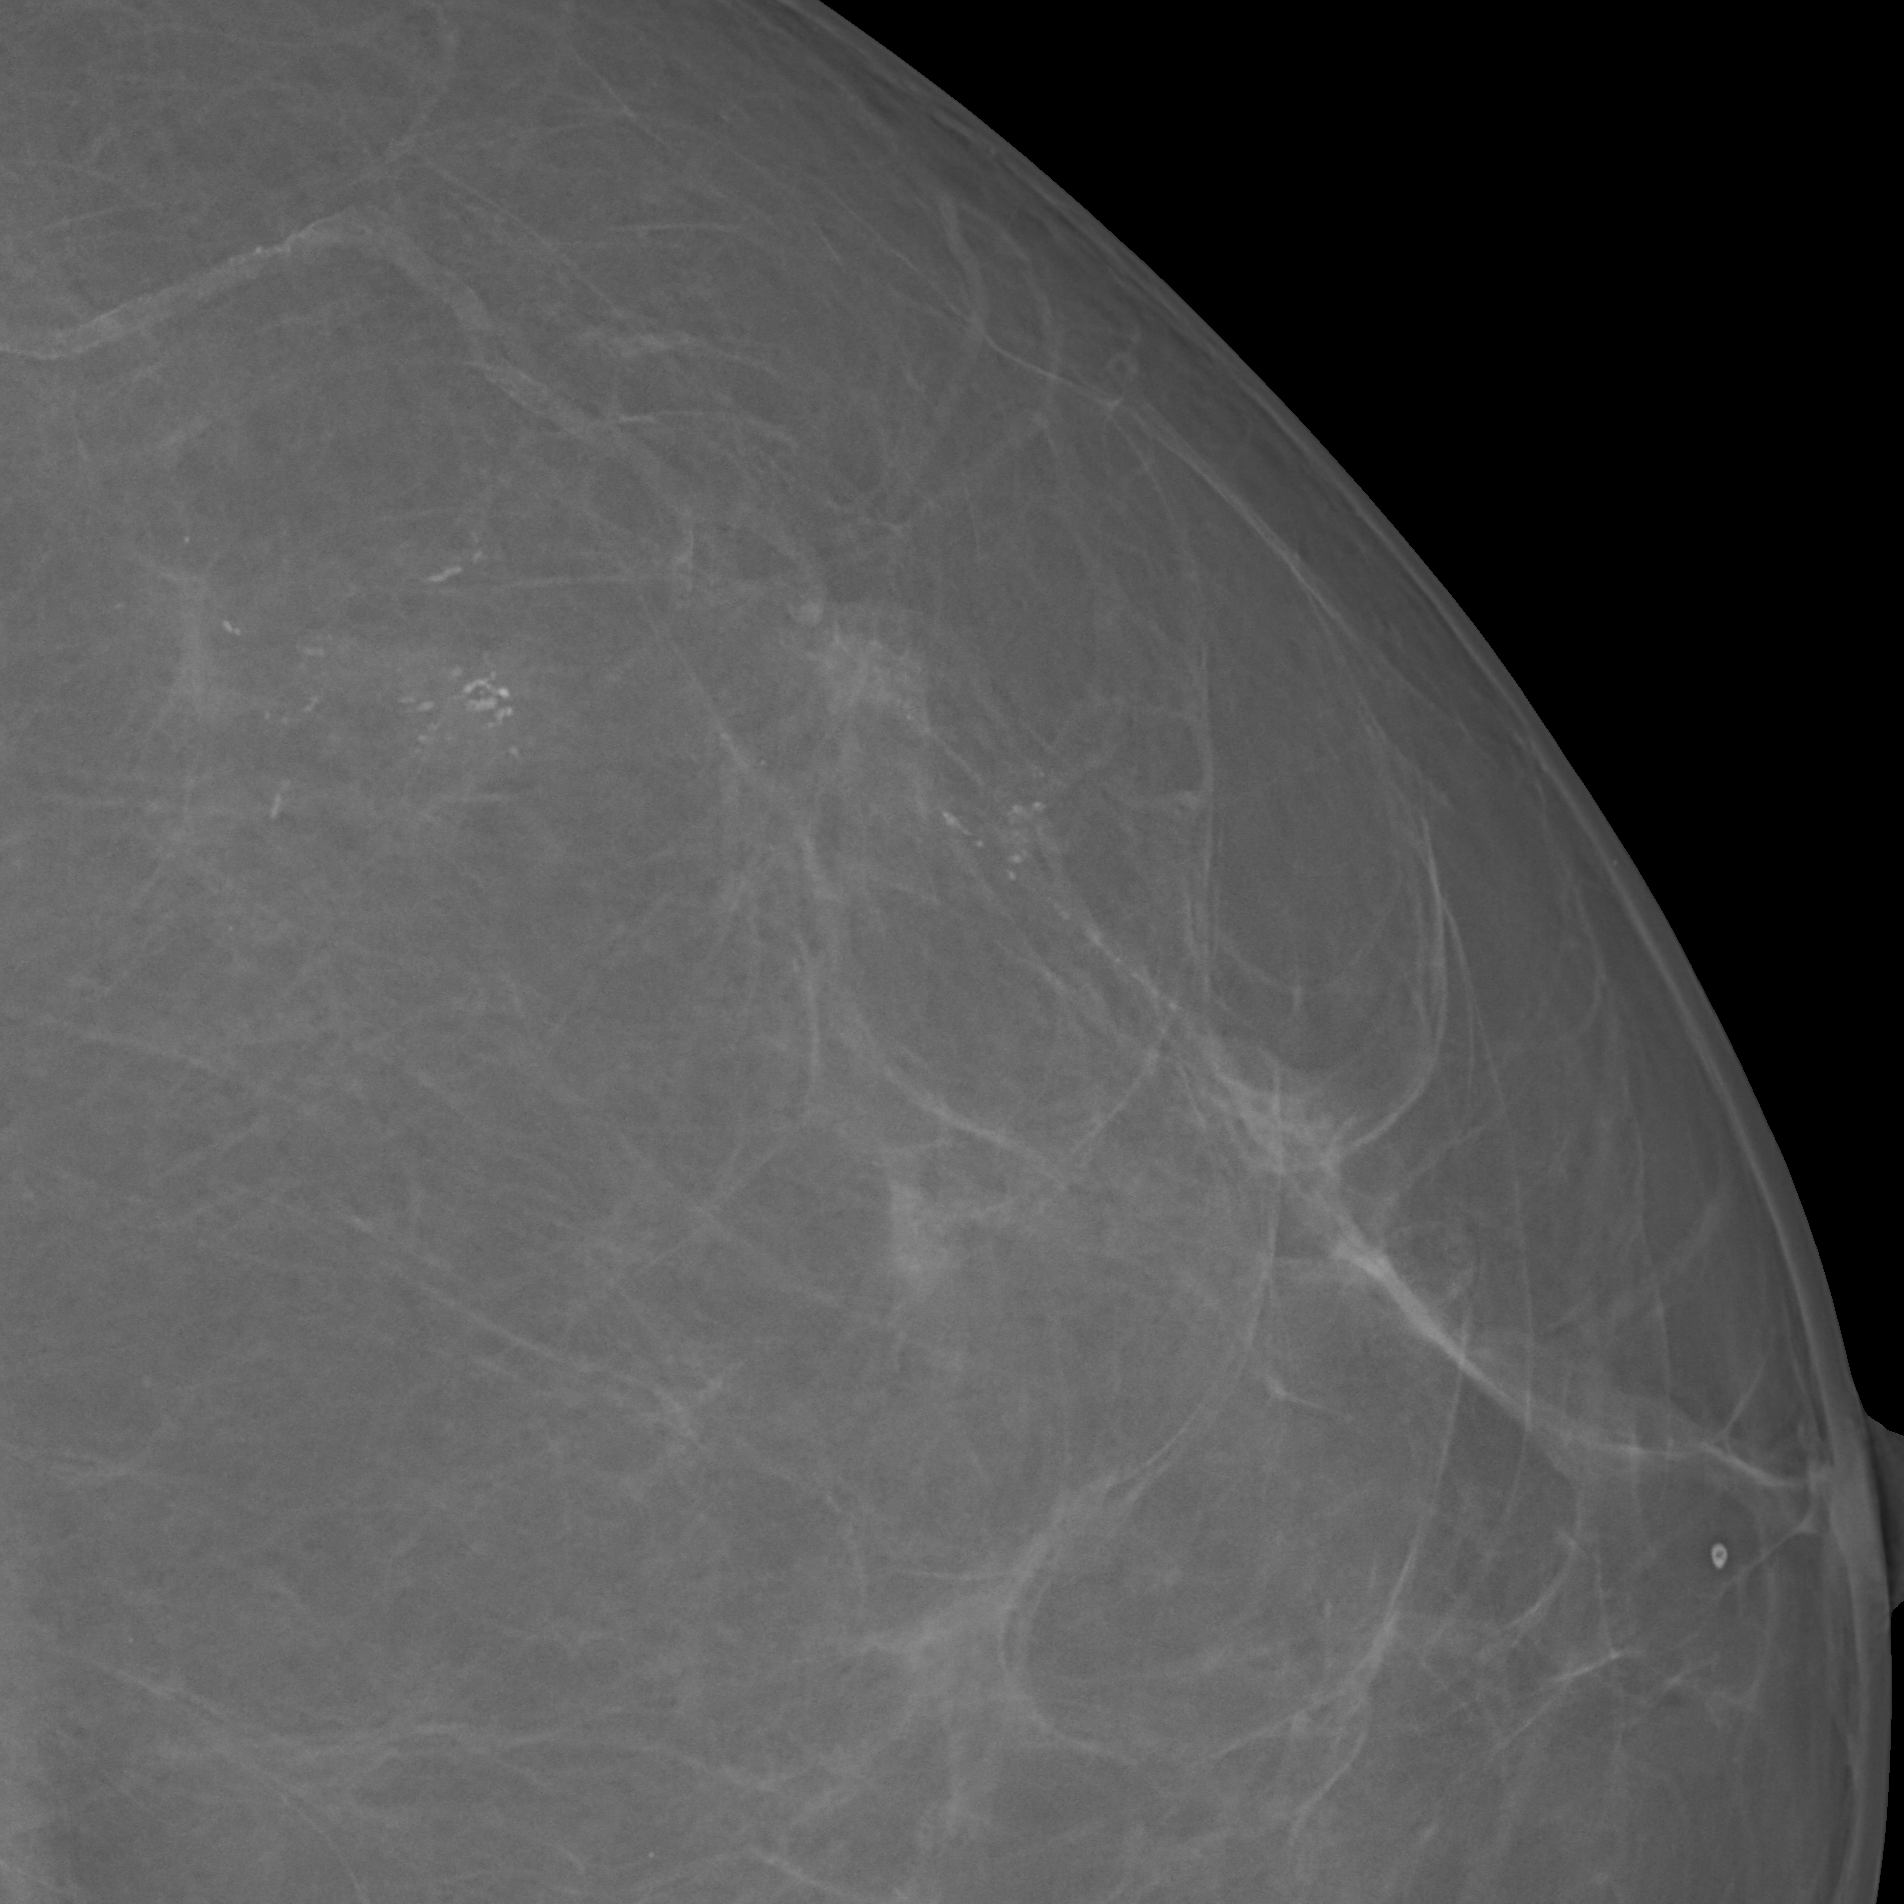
Close-up crop from a mammogram.
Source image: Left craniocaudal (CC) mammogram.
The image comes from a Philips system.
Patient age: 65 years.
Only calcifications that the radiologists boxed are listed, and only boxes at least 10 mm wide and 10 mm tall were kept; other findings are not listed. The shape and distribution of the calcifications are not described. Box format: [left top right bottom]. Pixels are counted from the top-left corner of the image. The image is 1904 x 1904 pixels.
Marked: calcifications, at [91 516 1255 1068].